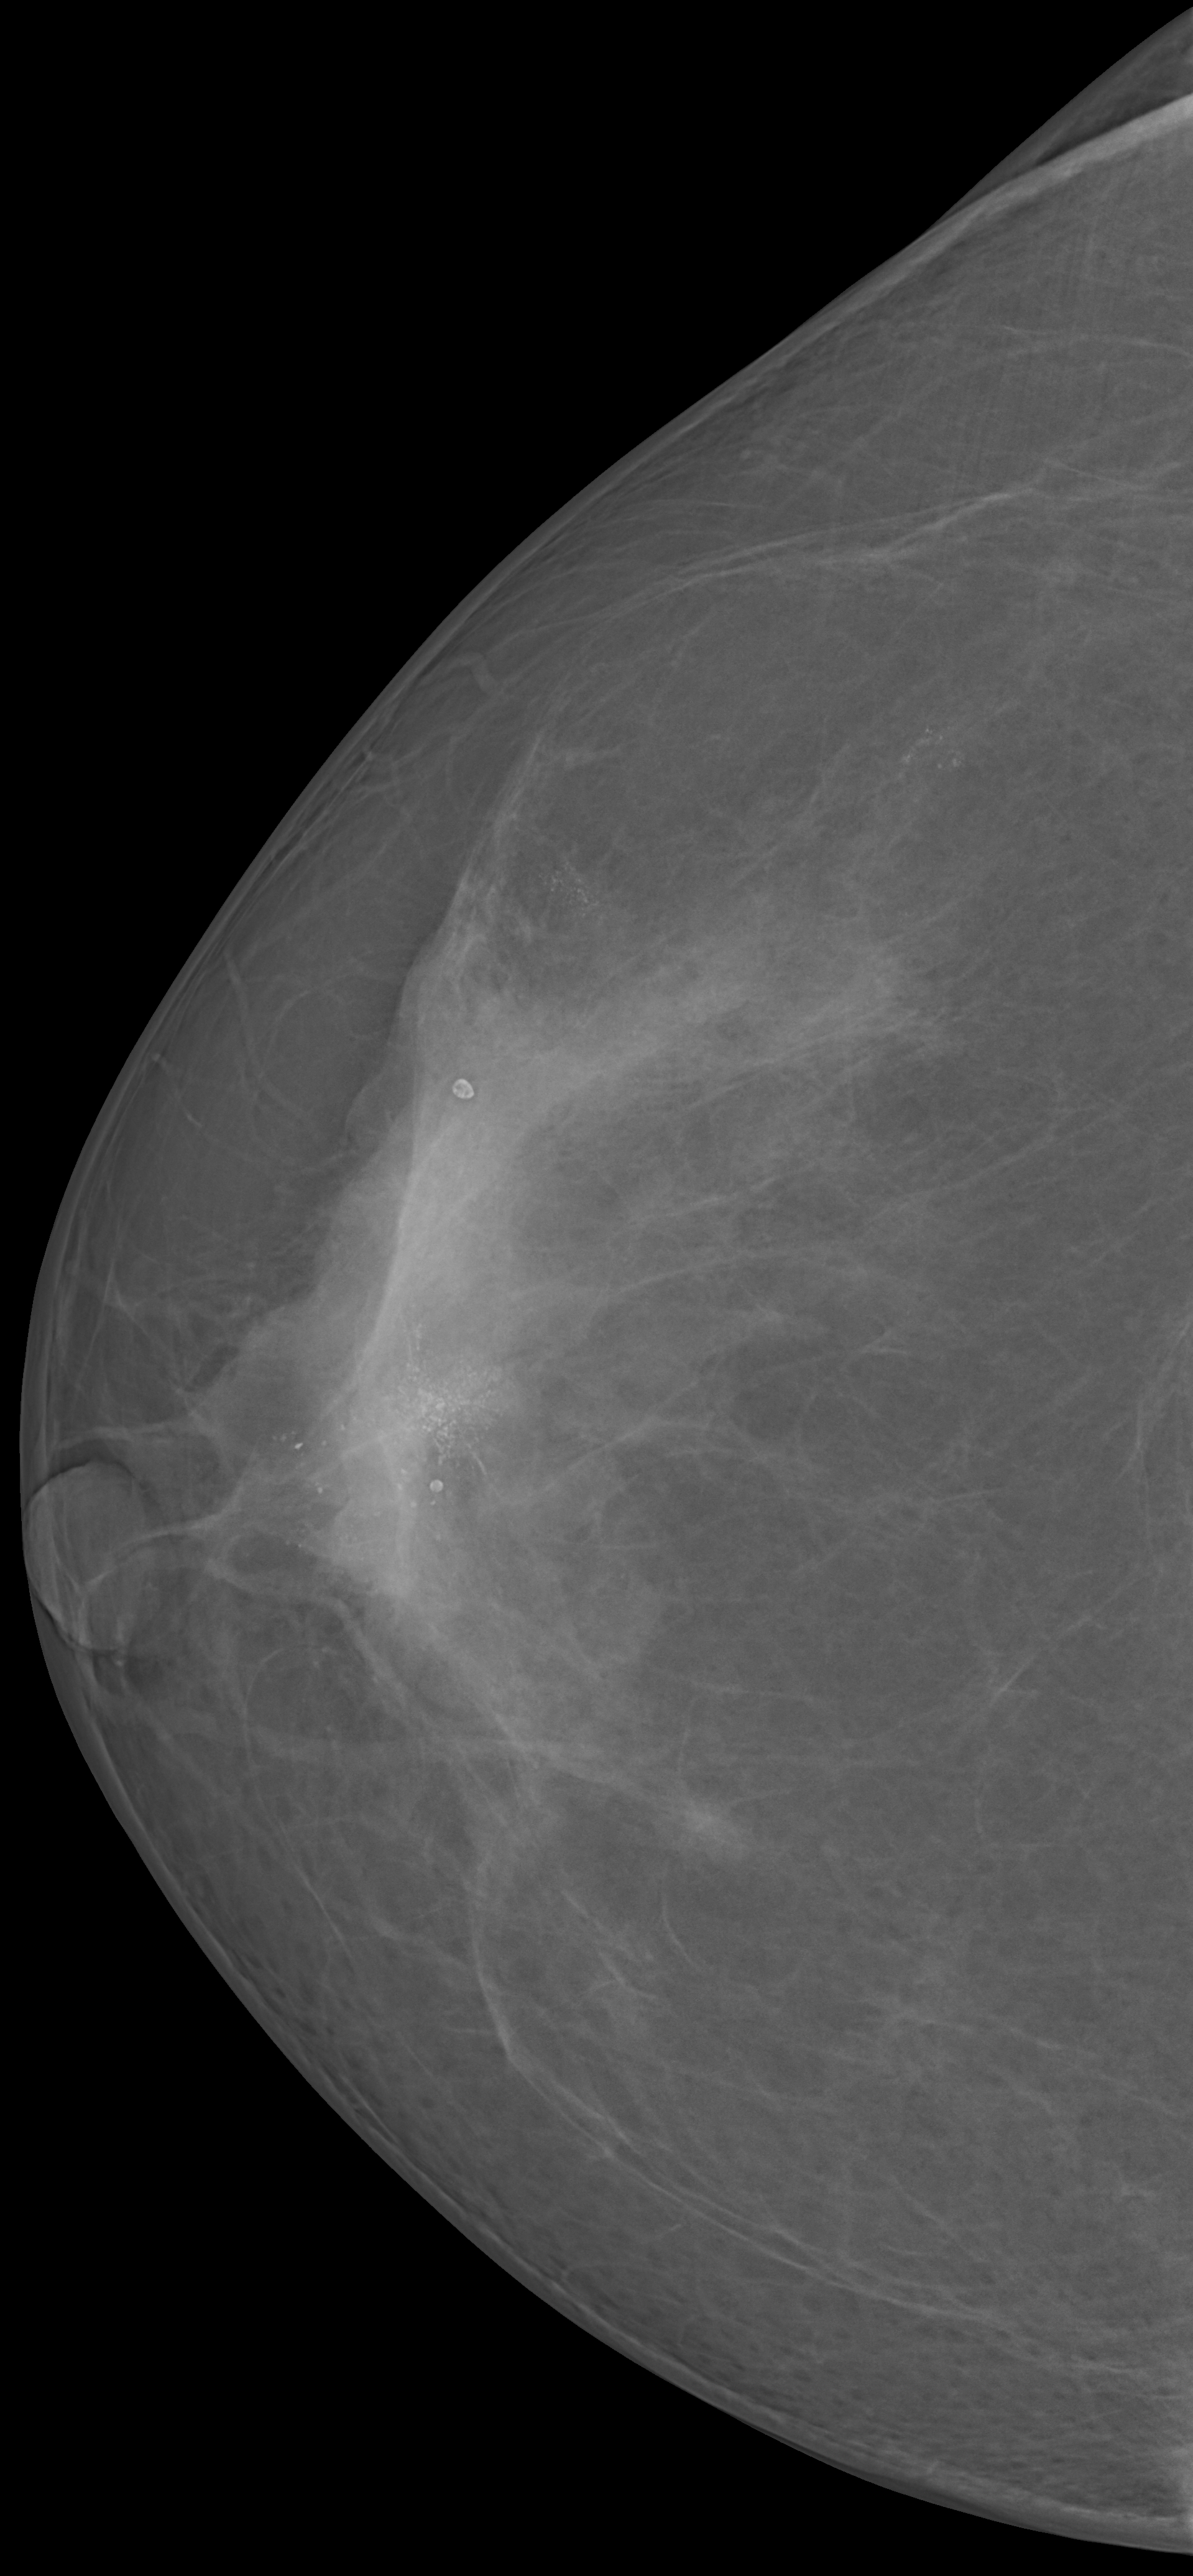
Right CC mammogram.
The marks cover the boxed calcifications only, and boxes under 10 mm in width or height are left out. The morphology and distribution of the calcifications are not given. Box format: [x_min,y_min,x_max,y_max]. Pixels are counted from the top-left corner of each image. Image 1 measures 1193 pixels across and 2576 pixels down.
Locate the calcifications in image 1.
Marked in image 1: calcifications, at [157,1345,538,1611].
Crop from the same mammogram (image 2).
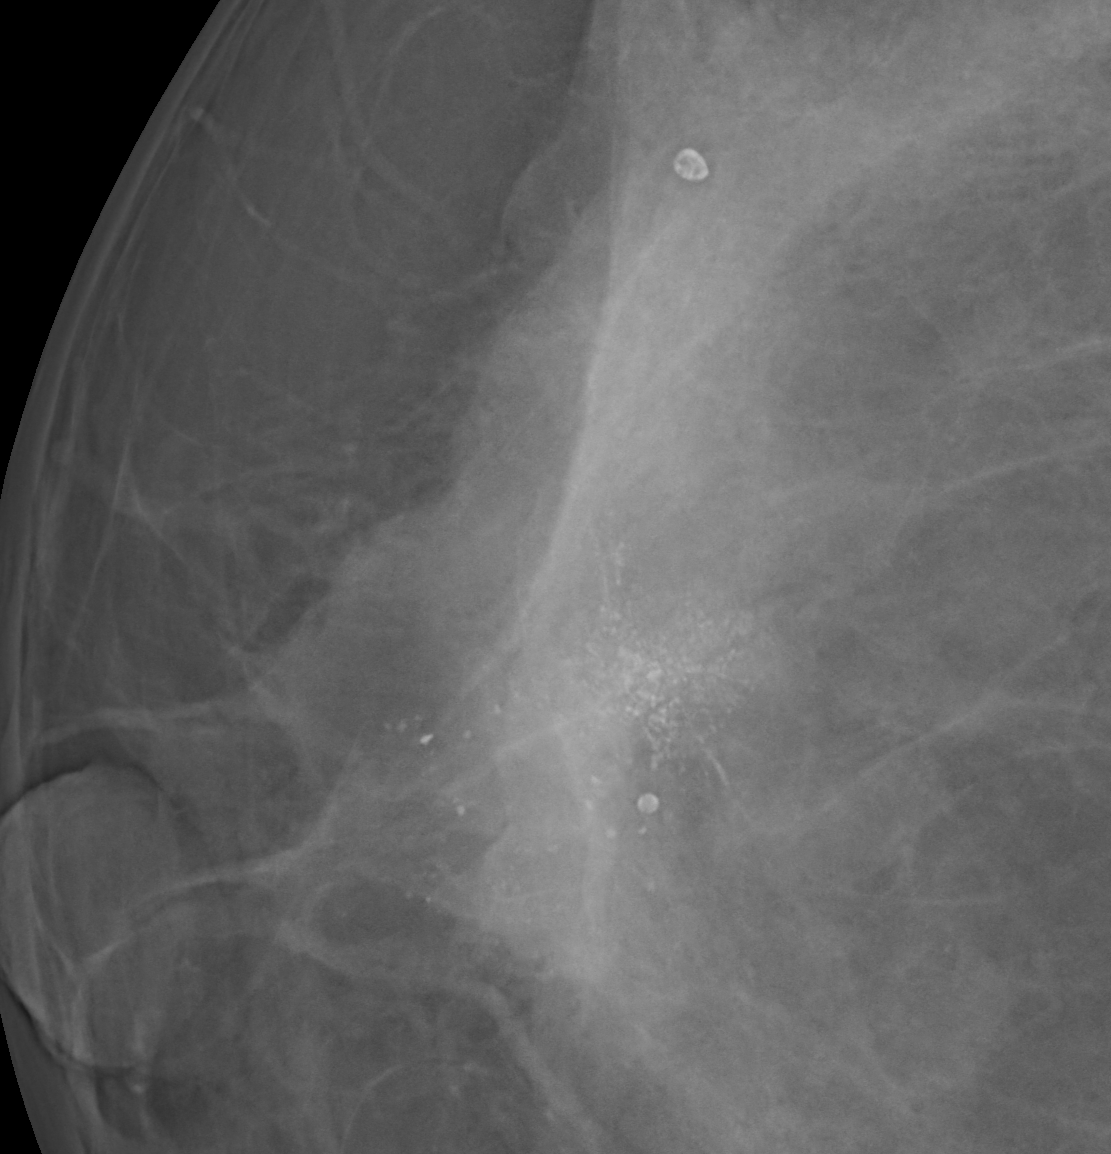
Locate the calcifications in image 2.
Marked in image 2: calcifications, at [199,577,811,1005].